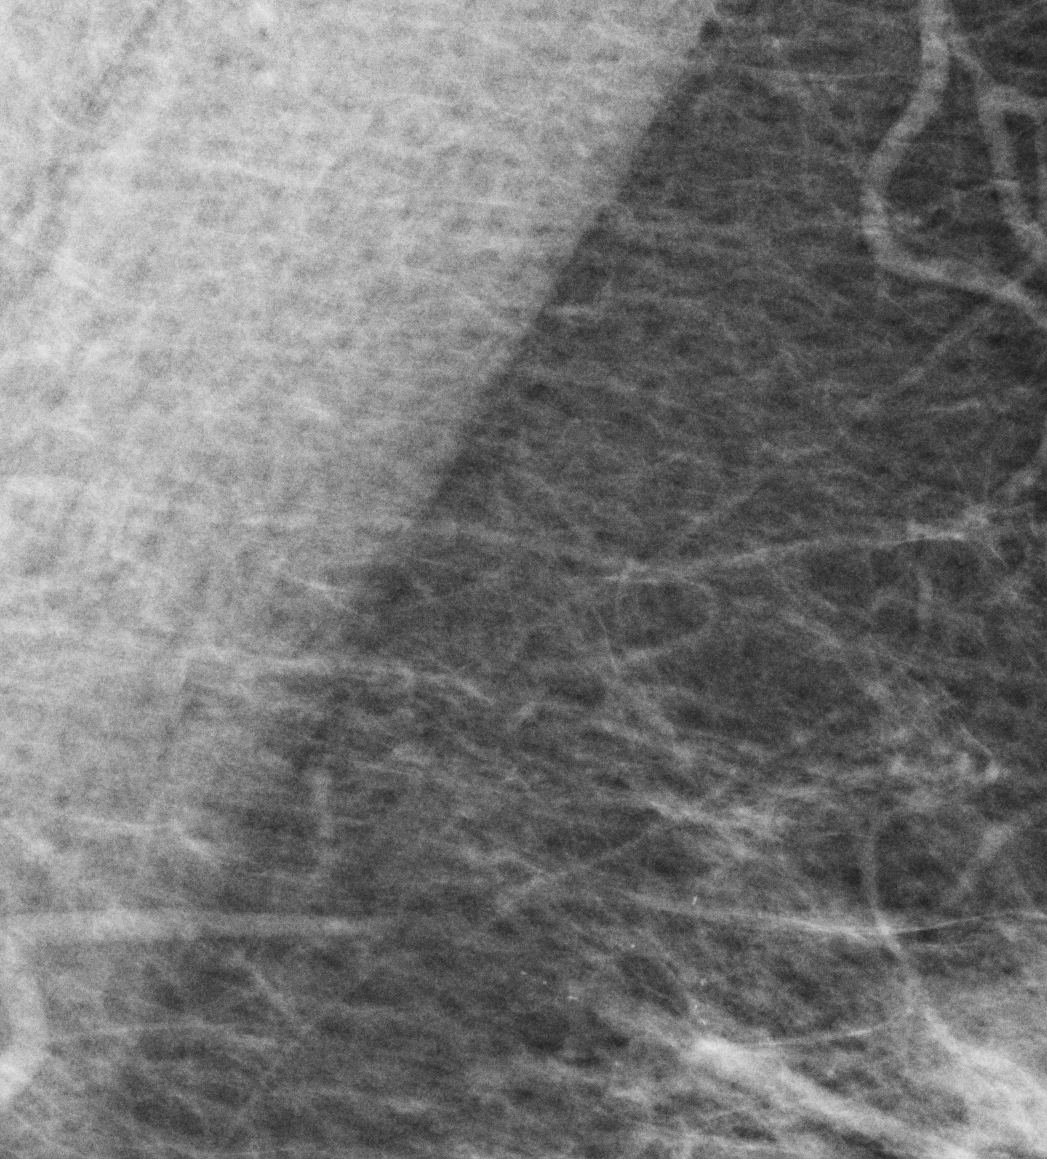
Cropped detail of a digital mammogram.
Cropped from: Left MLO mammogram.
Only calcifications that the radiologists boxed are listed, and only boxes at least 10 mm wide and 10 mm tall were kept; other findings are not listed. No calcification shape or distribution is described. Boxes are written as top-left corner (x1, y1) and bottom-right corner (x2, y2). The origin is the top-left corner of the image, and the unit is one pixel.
{"finding": "calcifications", "boxes": [{"x1": 495, "y1": 893, "x2": 910, "y2": 1101}]}